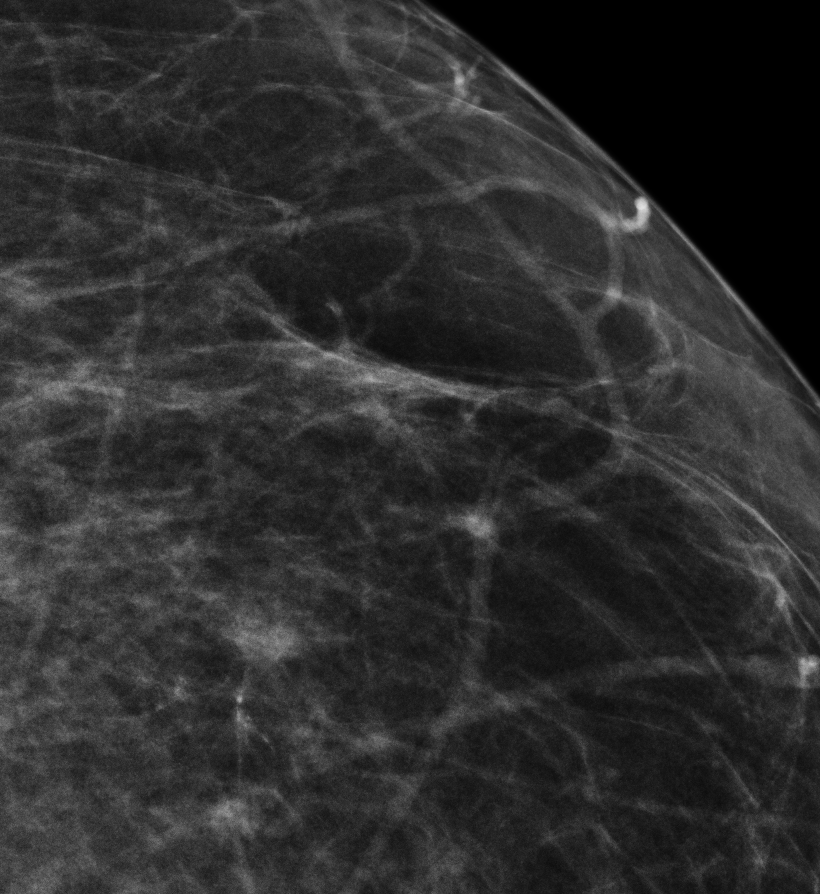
Close-up crop from a mammogram.
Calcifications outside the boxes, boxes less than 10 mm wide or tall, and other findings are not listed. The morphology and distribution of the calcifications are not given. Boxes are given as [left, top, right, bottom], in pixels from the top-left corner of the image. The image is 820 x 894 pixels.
Marked calcifications: [115, 614, 316, 829]